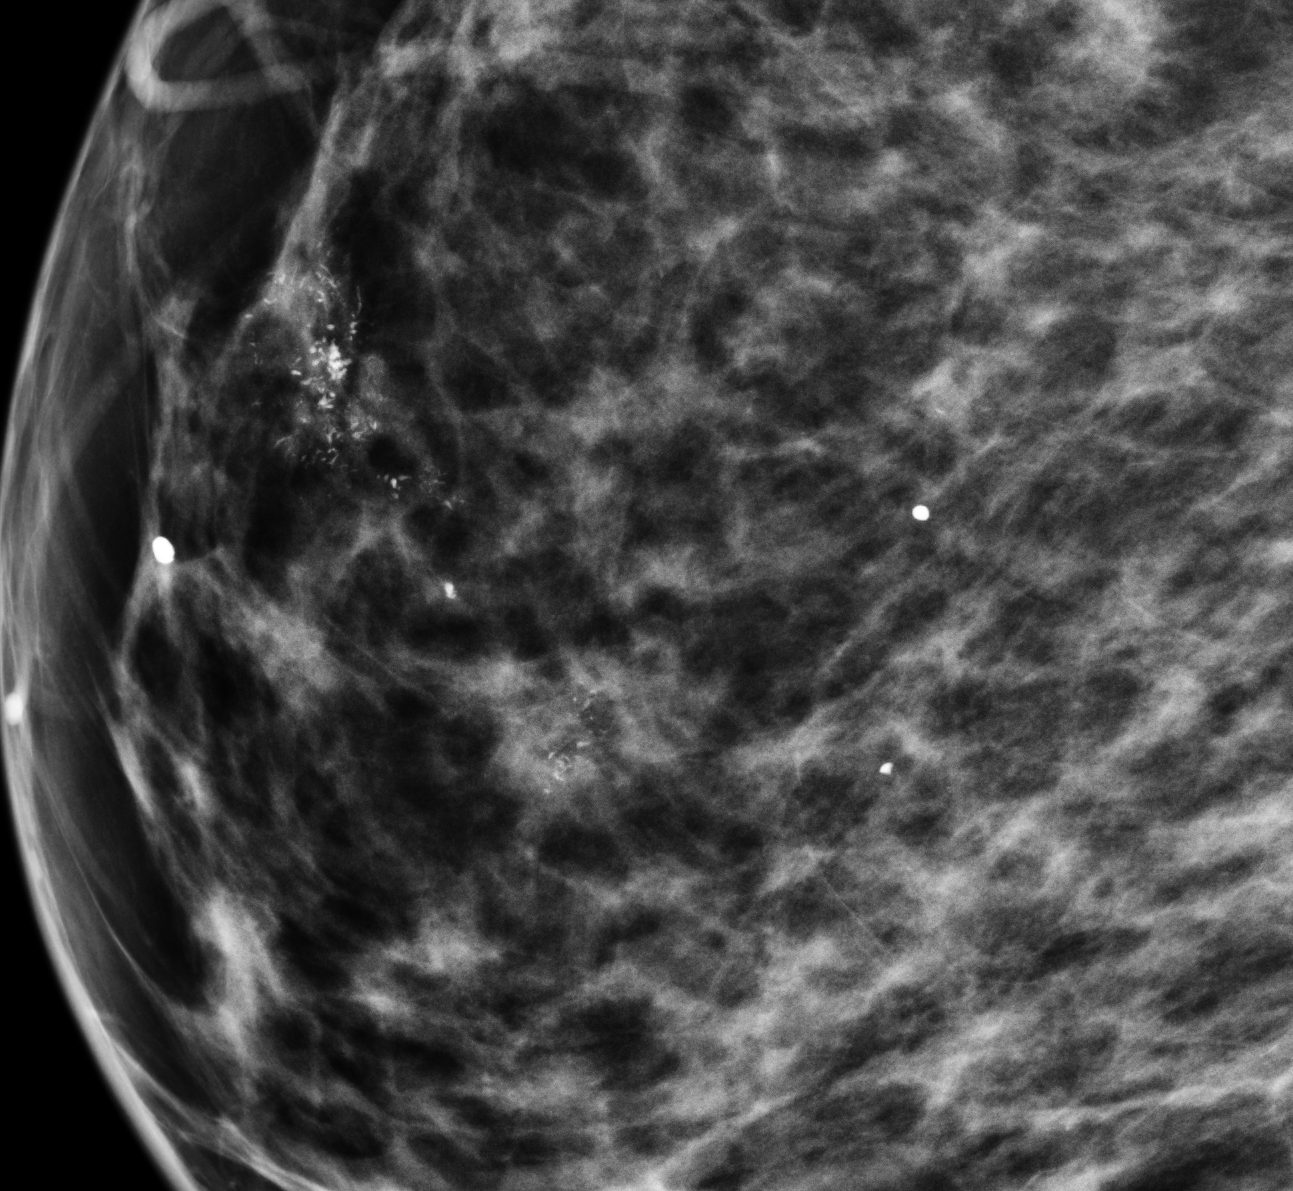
Close-up crop from a mammogram.
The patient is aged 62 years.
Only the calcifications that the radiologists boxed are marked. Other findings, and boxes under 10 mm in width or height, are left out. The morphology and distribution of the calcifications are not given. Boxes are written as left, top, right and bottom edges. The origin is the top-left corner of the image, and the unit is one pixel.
{"finding": "microcalcifications", "boxes": [{"left": 244, "top": 194, "right": 413, "bottom": 483}, {"left": 462, "top": 633, "right": 681, "bottom": 820}]}